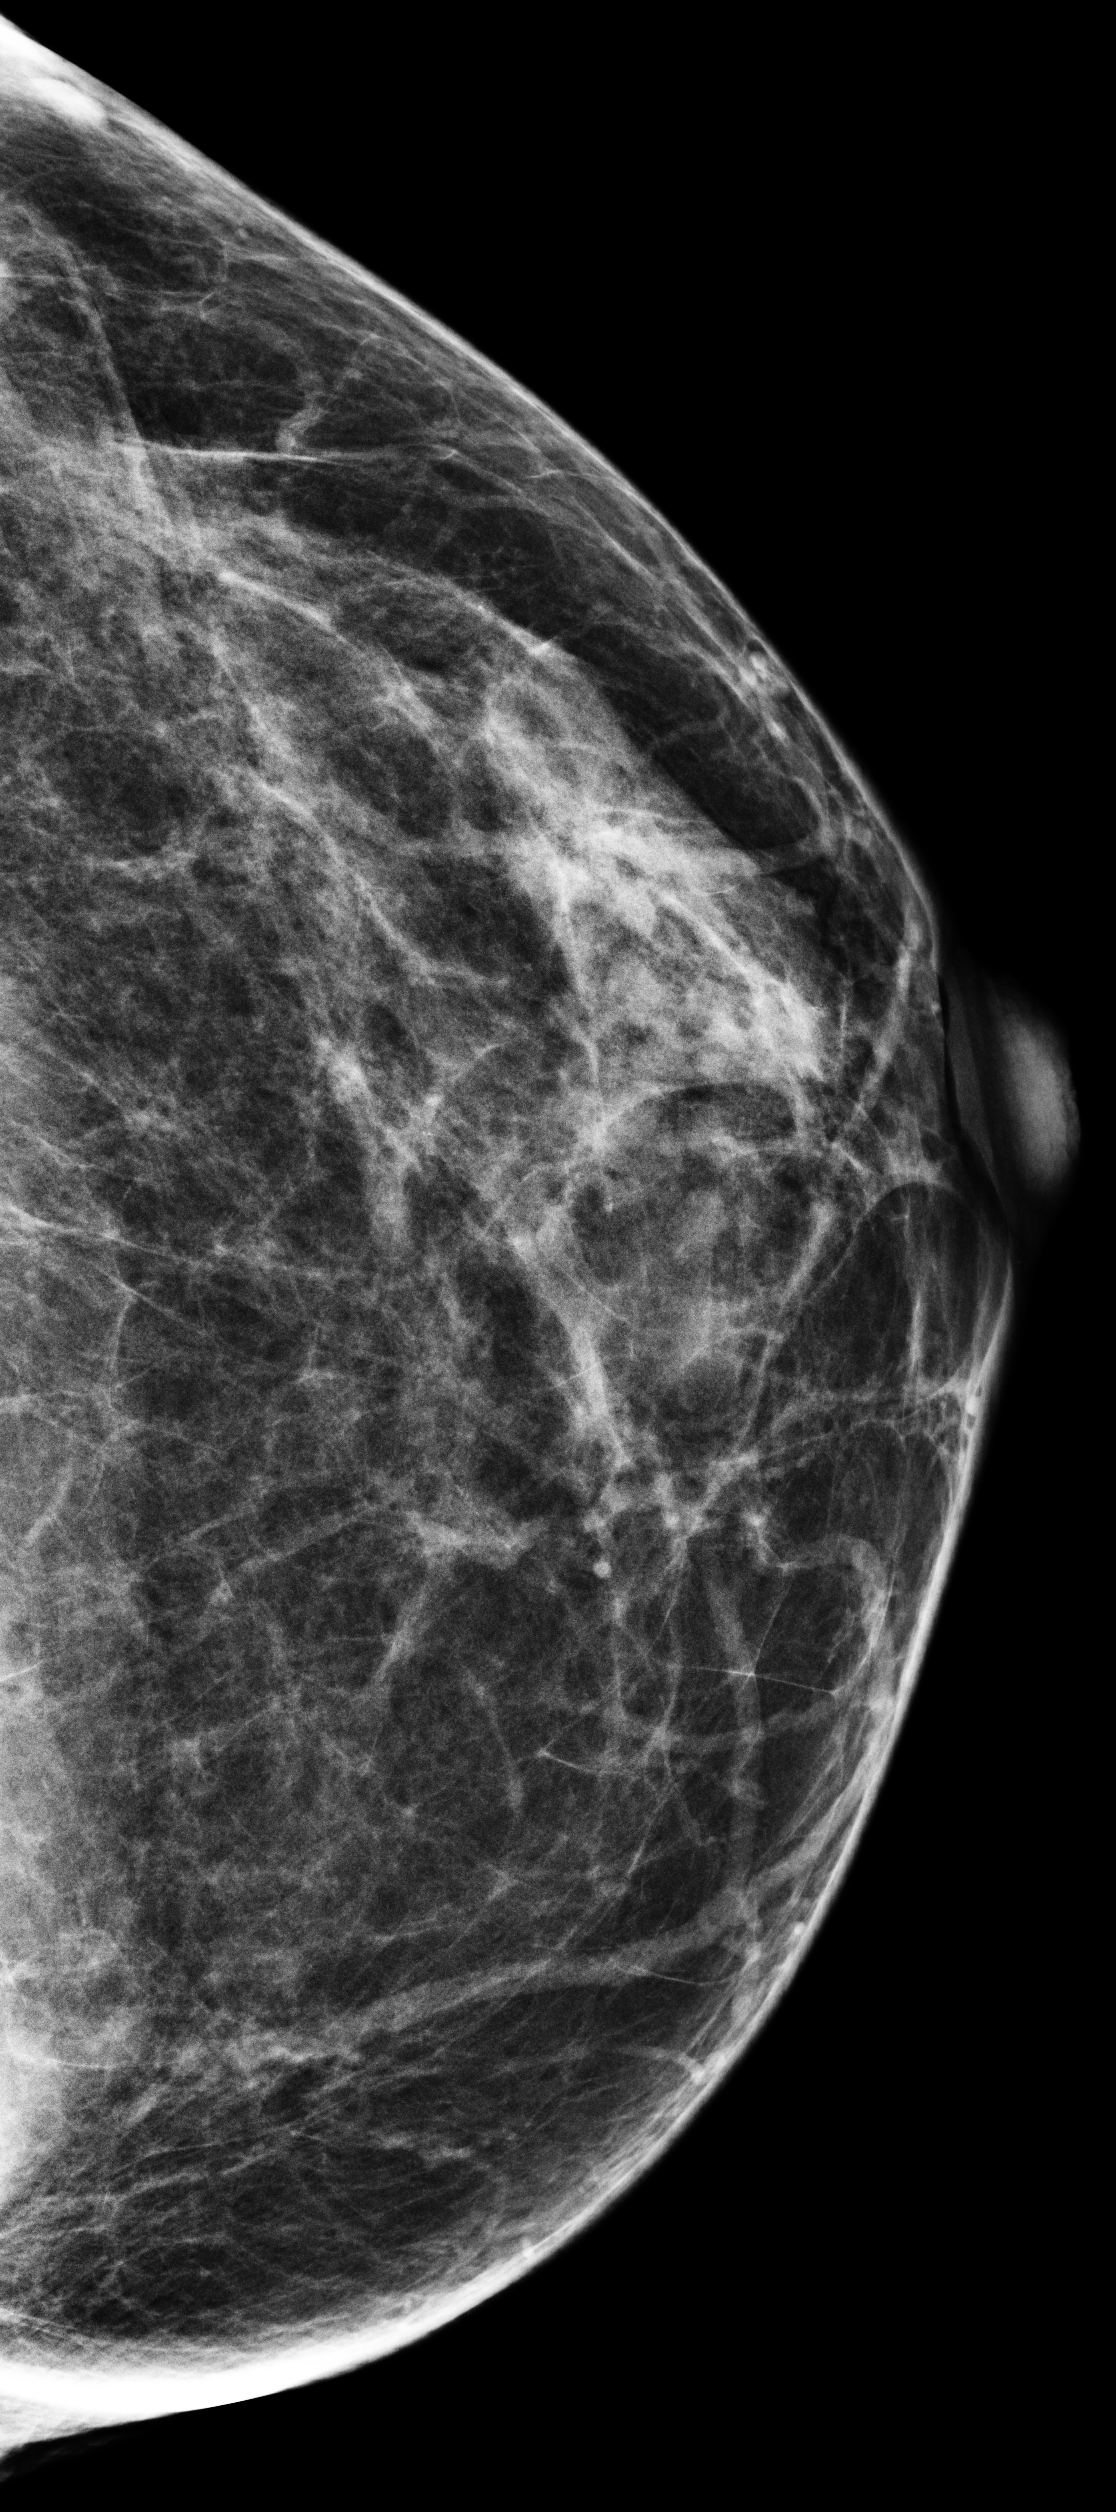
Digital mammography, left breast, craniocaudal projection.
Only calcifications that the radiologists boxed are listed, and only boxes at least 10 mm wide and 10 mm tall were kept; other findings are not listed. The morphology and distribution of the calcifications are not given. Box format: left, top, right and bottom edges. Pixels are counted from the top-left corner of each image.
Marked microcalcifications in image 1: {"left": 330, "top": 1048, "right": 488, "bottom": 1194}; {"left": 335, "top": 1428, "right": 557, "bottom": 1647}
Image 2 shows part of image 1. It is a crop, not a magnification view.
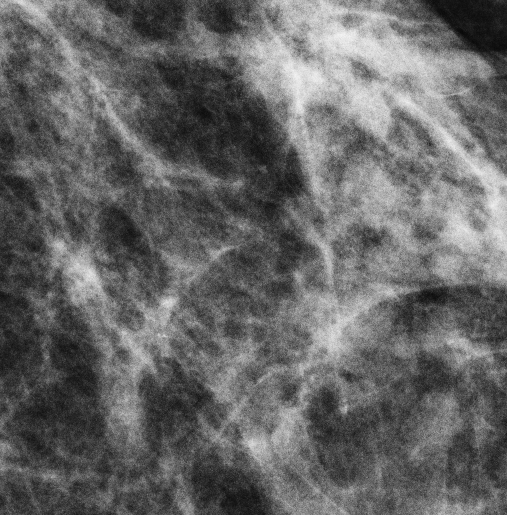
Marked microcalcifications in image 2: {"left": 65, "top": 250, "right": 223, "bottom": 396}
Image 2 contains the first of the boxes listed for image 1.
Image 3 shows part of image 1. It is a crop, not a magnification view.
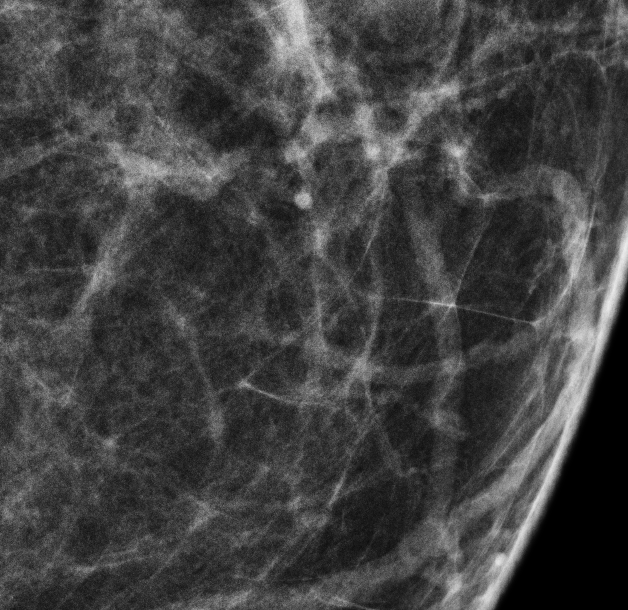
Marked microcalcifications in image 3: {"left": 36, "top": 59, "right": 258, "bottom": 278}
Image 3 contains the second of the boxes listed for image 1.